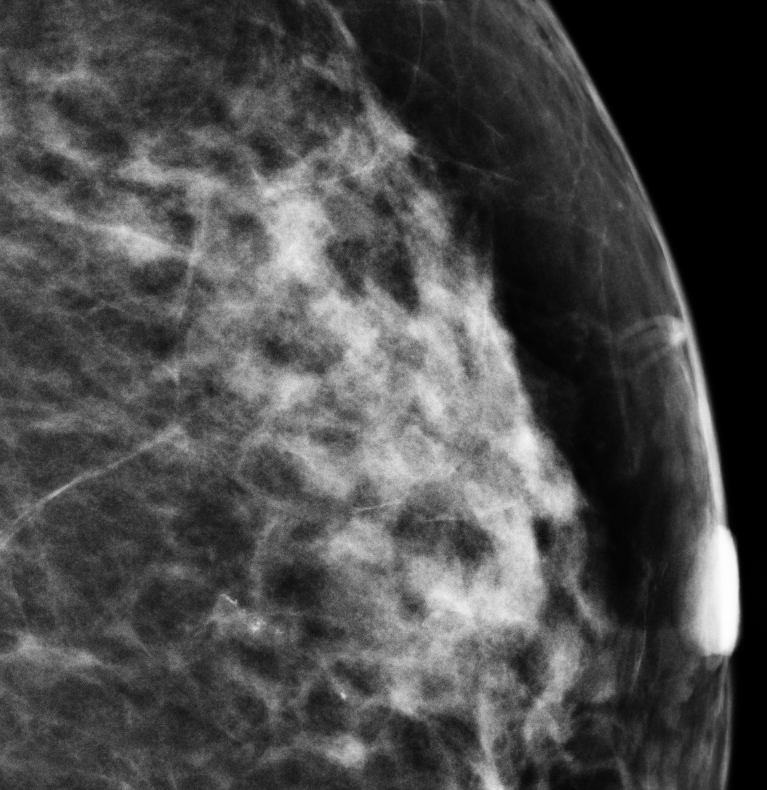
Part of a mammogram, cropped from the full view.
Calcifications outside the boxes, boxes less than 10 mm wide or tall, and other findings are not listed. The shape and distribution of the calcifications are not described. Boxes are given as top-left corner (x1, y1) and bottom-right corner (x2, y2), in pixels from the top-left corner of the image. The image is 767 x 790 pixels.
Marked calcifications: (x1=187, y1=554, x2=376, y2=725)